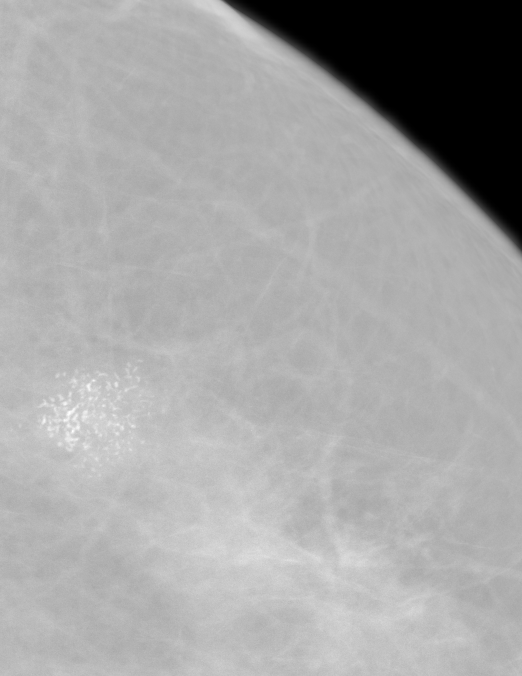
Cropped detail of a digital mammogram.
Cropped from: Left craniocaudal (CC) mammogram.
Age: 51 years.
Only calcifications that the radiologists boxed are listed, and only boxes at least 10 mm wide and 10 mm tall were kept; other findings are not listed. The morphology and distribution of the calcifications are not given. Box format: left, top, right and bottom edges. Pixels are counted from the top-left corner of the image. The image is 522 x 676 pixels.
Microcalcifications are marked (one box): (left=31, top=361, right=163, bottom=483).